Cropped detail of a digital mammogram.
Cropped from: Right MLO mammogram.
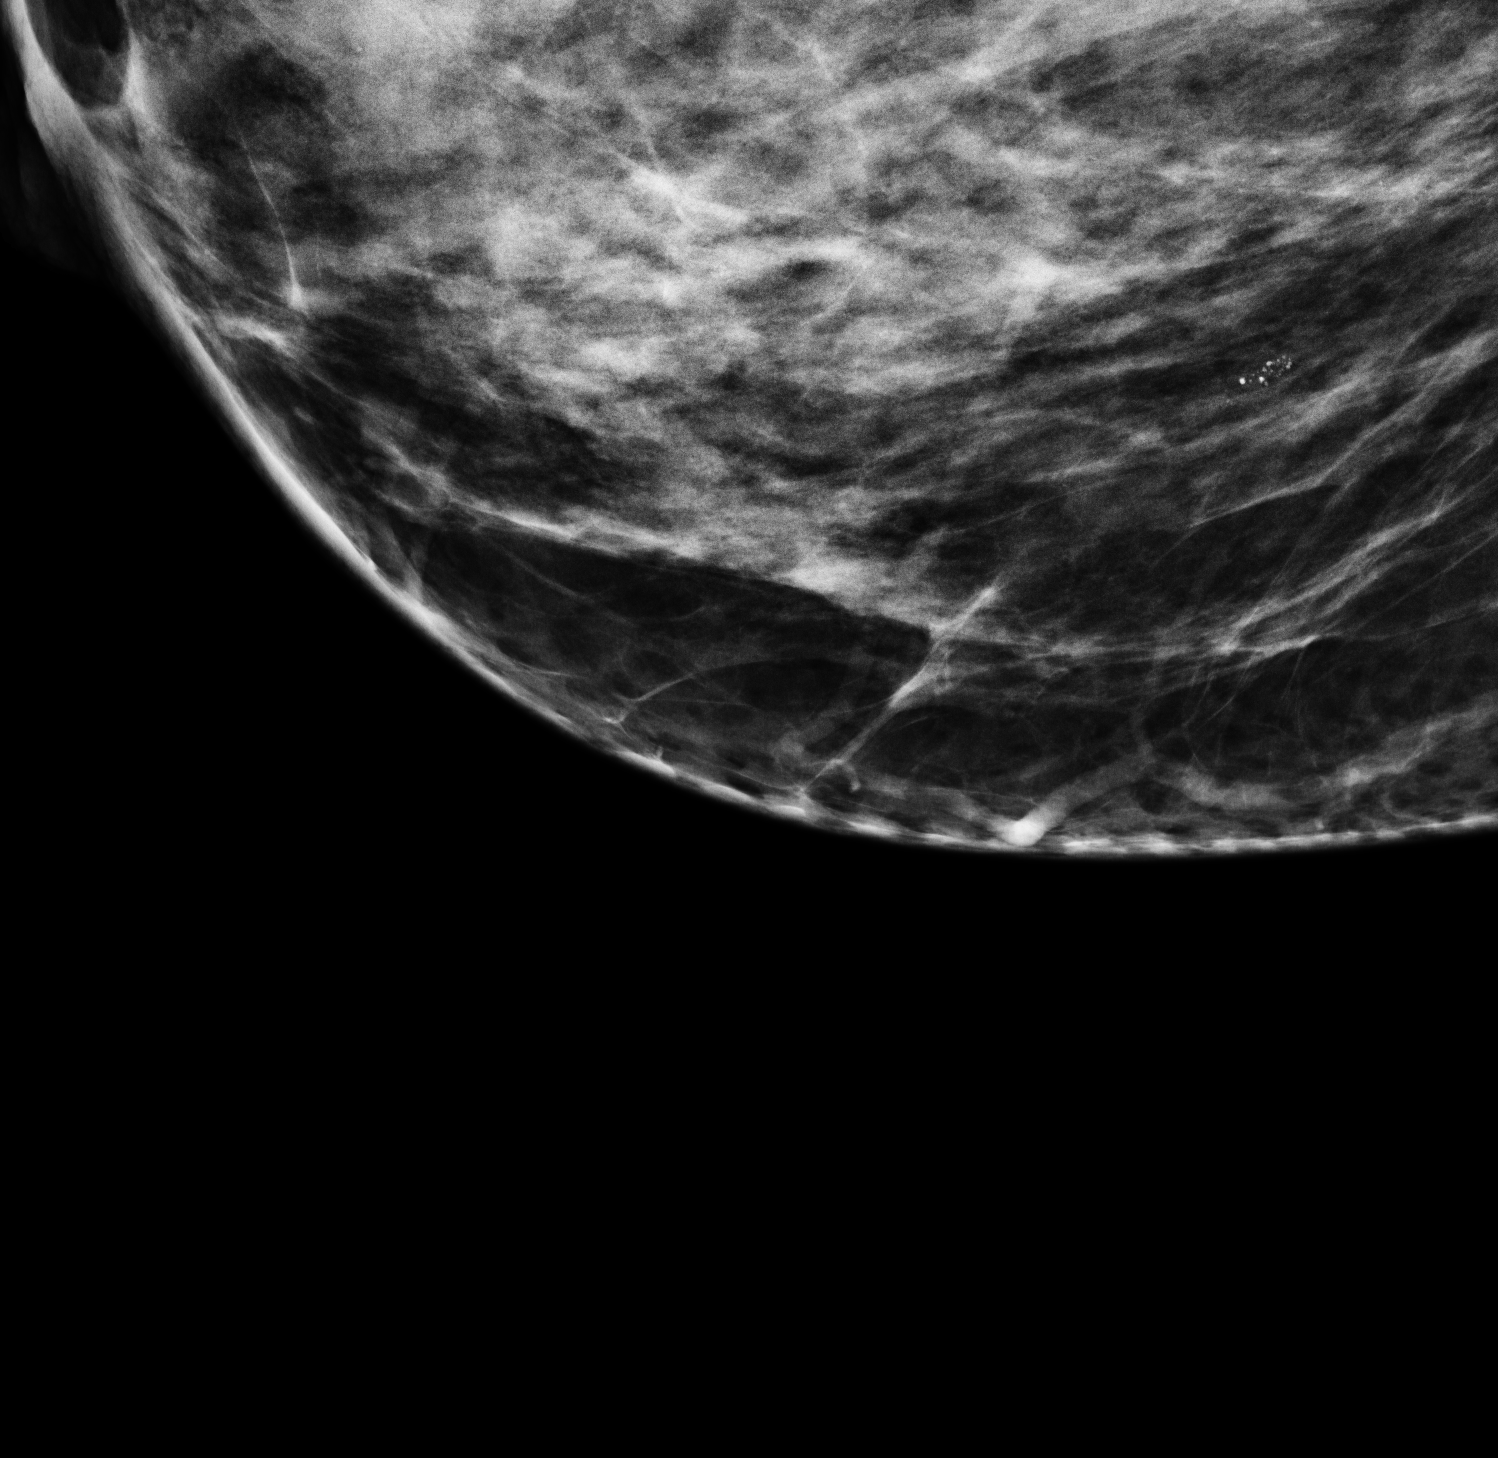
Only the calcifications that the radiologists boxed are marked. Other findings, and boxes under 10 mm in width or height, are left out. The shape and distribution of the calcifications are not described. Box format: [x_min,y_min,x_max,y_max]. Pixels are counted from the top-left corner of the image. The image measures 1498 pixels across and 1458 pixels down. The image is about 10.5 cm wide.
Microcalcifications are marked (one box): [1065,263,1457,499].
Size of the box: about 27 x 17 mm (width x height).